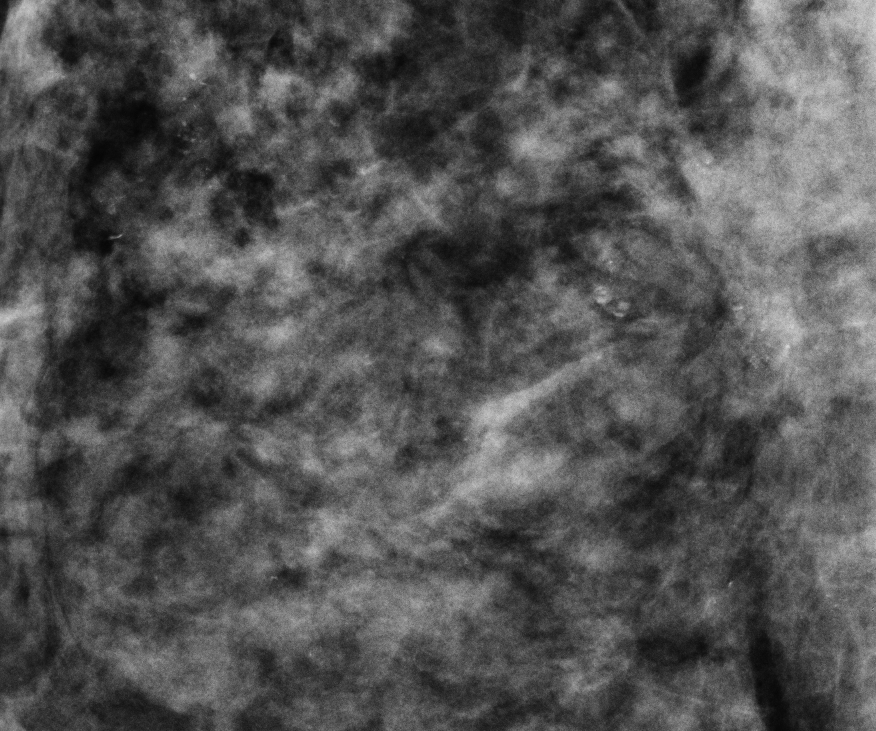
Part of a mammogram, cropped from the full view.
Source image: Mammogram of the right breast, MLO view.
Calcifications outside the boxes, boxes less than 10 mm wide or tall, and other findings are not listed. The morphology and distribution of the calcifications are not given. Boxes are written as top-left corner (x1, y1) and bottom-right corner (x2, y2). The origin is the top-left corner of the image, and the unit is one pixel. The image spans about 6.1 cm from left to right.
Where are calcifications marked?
The radiologists marked microcalcifications: {"x1": 90, "y1": 327, "x2": 351, "y2": 552} and {"x1": 579, "y1": 184, "x2": 865, "y2": 482}.
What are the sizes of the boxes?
The boxes measure about 18 x 16 mm and 20 x 21 mm (width x height).